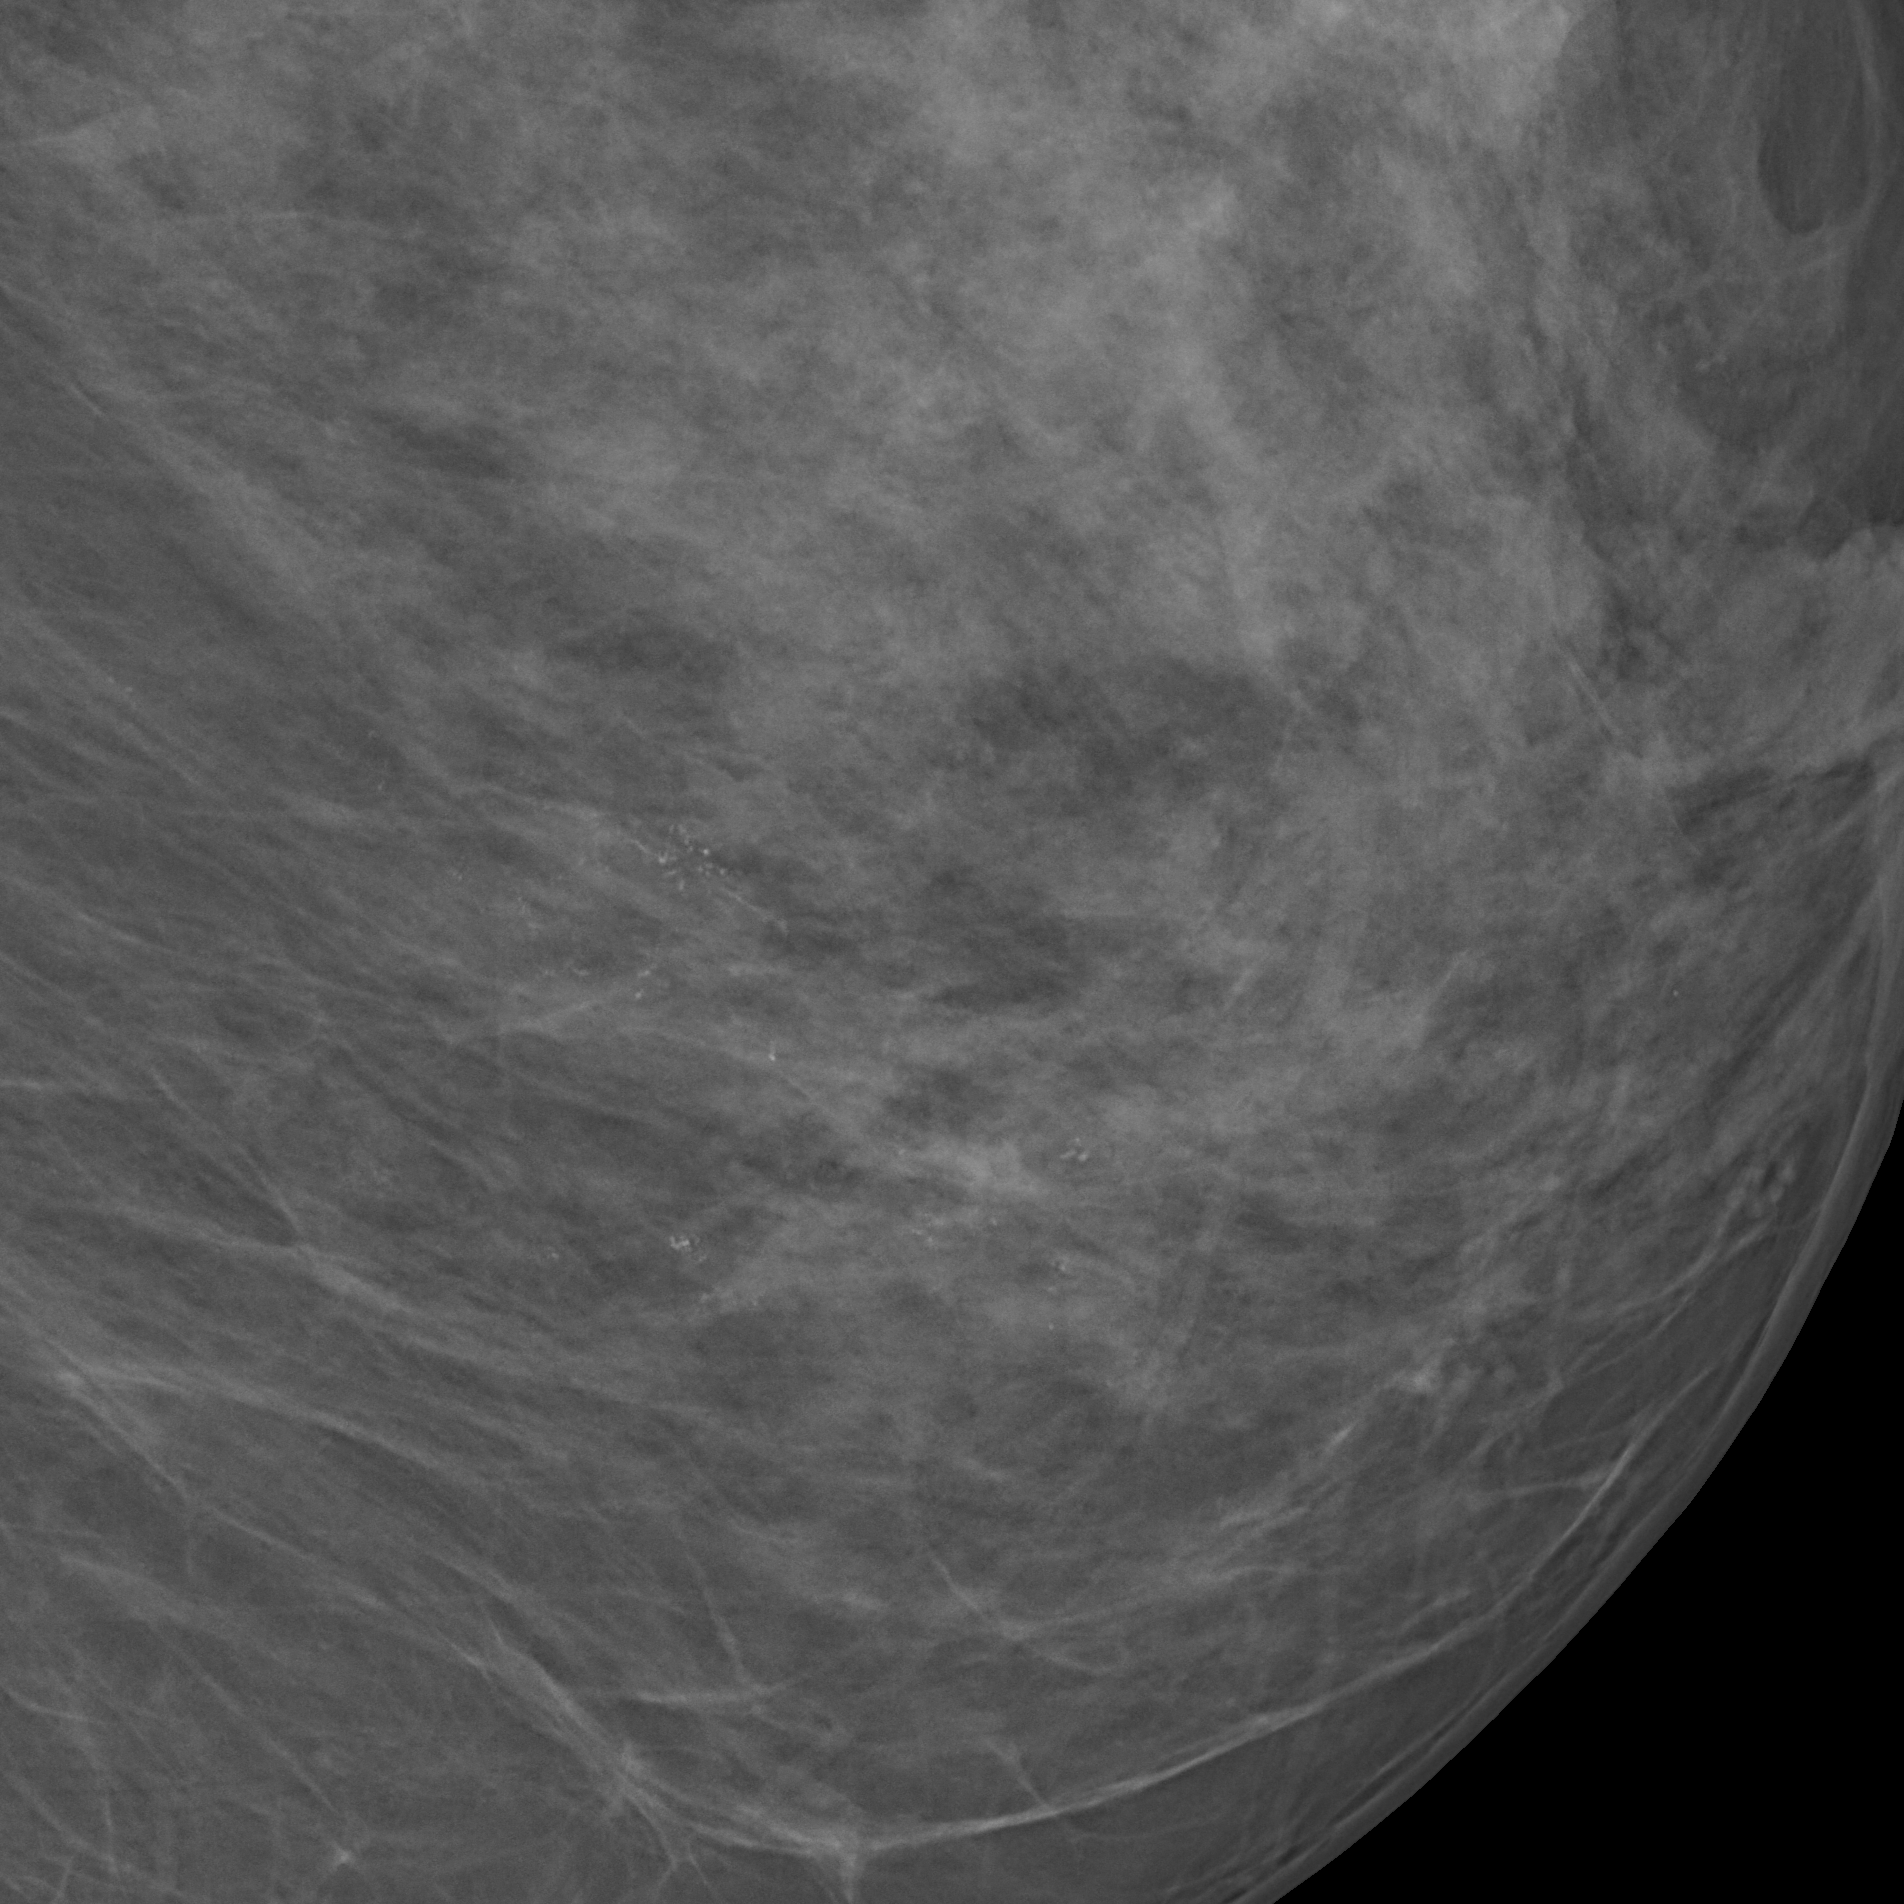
This image is cropped from a mammogram.
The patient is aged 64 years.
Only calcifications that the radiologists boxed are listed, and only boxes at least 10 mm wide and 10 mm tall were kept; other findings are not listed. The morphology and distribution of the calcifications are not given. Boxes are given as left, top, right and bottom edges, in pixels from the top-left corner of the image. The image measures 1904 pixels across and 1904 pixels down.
Calcifications are marked (one box): (left=472, top=746, right=1231, bottom=1363).